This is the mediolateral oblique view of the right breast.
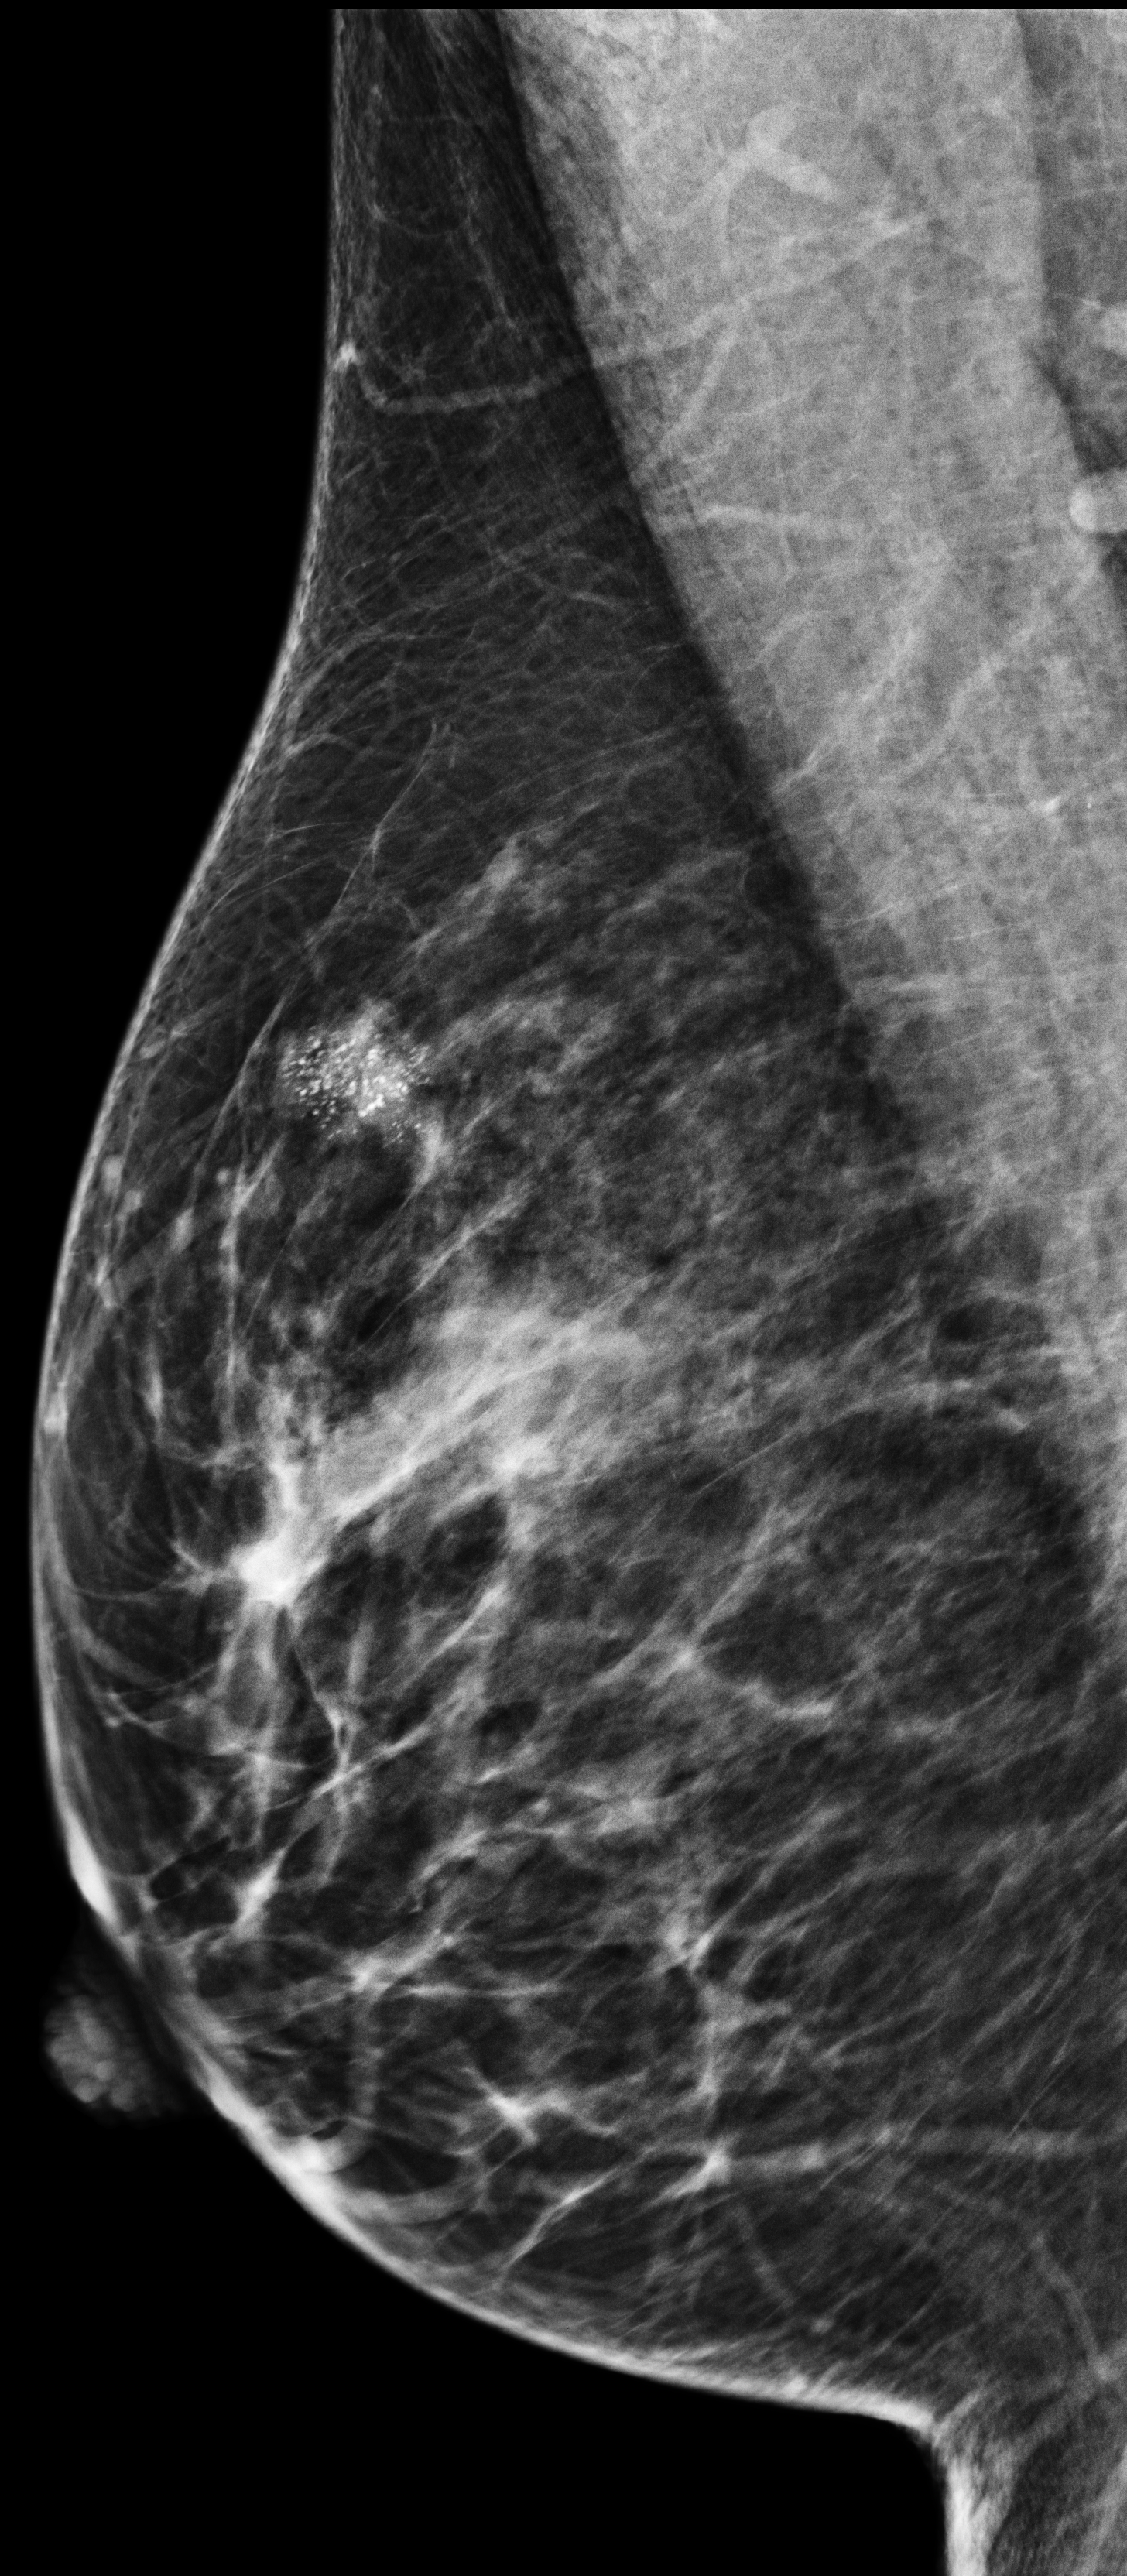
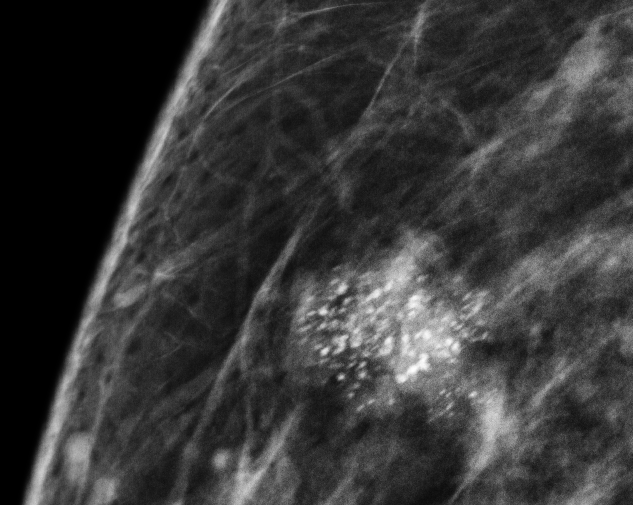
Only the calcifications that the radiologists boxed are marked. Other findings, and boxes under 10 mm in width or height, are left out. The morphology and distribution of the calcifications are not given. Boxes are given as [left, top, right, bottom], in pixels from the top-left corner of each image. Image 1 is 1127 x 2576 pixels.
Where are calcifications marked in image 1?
In image 1, one box marks microcalcifications, at [258, 989, 466, 1174].
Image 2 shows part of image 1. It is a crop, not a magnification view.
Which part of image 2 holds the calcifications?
In image 2, the box around the marked calcifications lies at [266, 218, 535, 457].